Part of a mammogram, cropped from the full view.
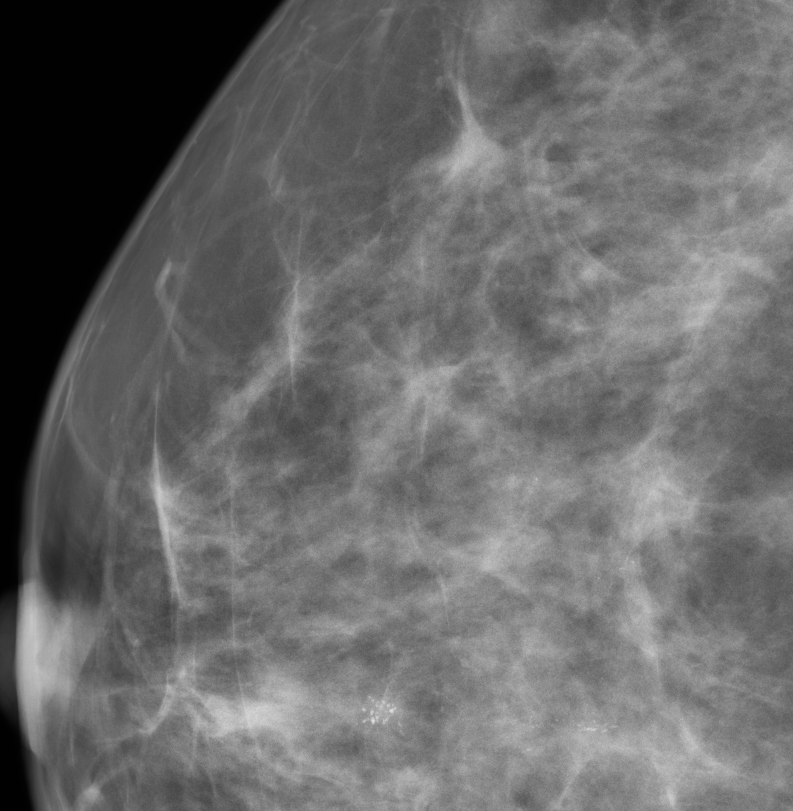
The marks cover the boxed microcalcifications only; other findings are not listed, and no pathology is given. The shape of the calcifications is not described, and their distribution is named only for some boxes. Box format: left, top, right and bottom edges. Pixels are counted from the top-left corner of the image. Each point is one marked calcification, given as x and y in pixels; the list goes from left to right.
Microcalcifications are marked (one box): (left=336, top=657, right=627, bottom=772).
19 individual microcalcifications are marked: (x=363, y=709), (x=363, y=721), (x=369, y=697), (x=372, y=700), (x=372, y=711), (x=373, y=720), (x=383, y=702), (x=385, y=720), (x=388, y=705), (x=391, y=710), (x=399, y=724), (x=528, y=749), (x=532, y=726), (x=556, y=719), (x=579, y=725), (x=593, y=729), (x=594, y=721), (x=604, y=730), (x=614, y=726).